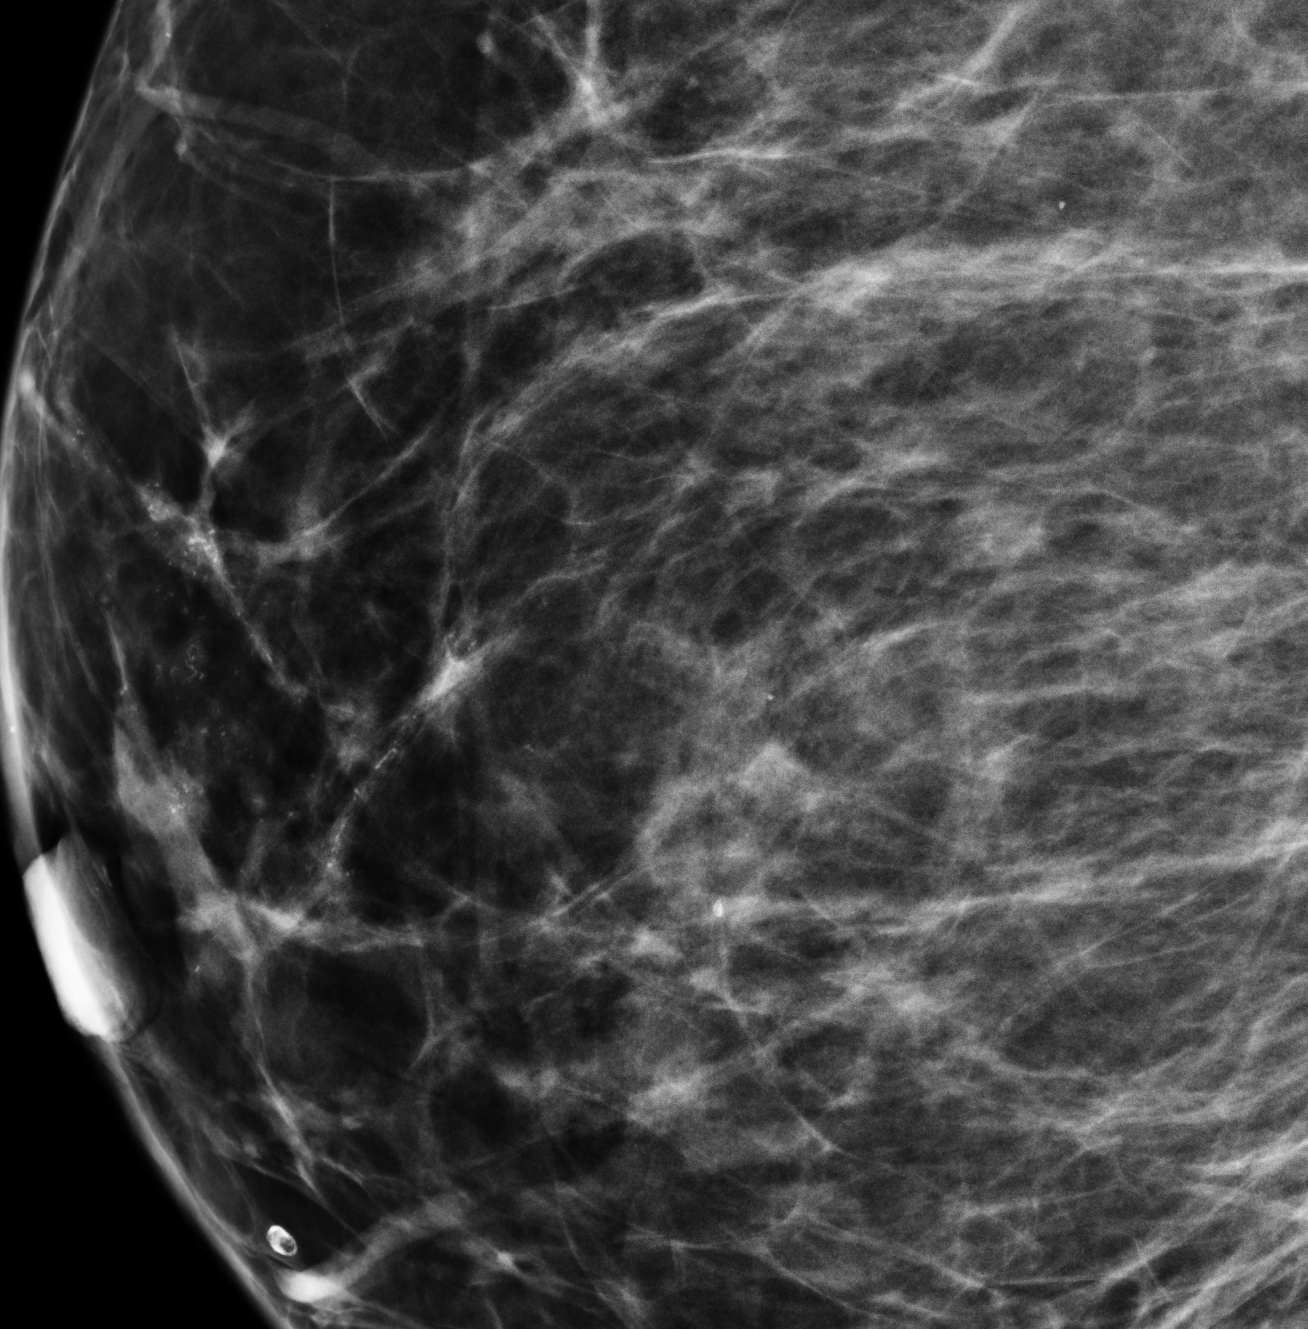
Close-up crop from a mammogram.
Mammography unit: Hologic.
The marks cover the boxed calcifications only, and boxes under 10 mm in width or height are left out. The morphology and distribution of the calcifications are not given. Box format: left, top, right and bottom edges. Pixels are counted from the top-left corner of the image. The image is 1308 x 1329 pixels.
Marked microcalcifications: {"left": 62, "top": 418, "right": 586, "bottom": 919}